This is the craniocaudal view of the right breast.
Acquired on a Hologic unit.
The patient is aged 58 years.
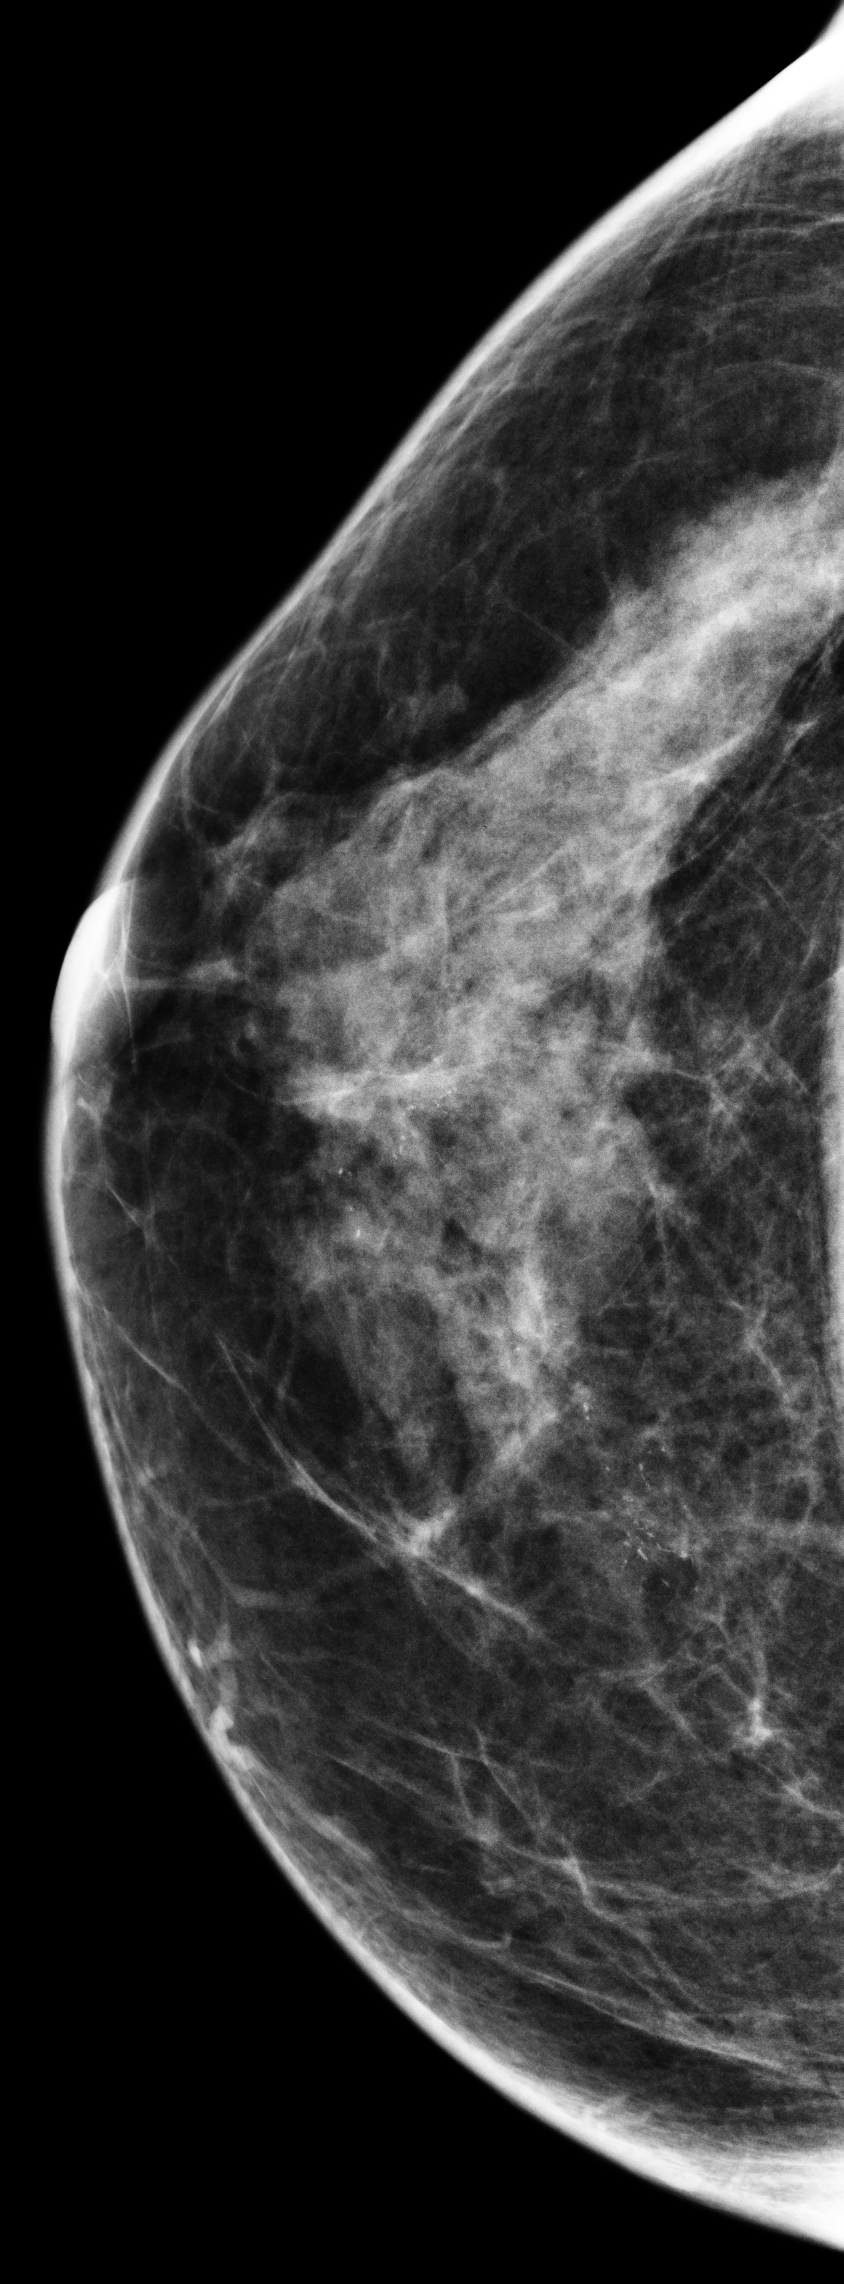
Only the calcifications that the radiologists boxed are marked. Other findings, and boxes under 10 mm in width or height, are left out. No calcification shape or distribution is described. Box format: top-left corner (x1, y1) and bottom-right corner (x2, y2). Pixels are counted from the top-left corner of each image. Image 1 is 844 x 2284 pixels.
Marked microcalcifications in image 1: {"x1": 279, "y1": 996, "x2": 484, "y2": 1226}; {"x1": 543, "y1": 1387, "x2": 734, "y2": 1616}
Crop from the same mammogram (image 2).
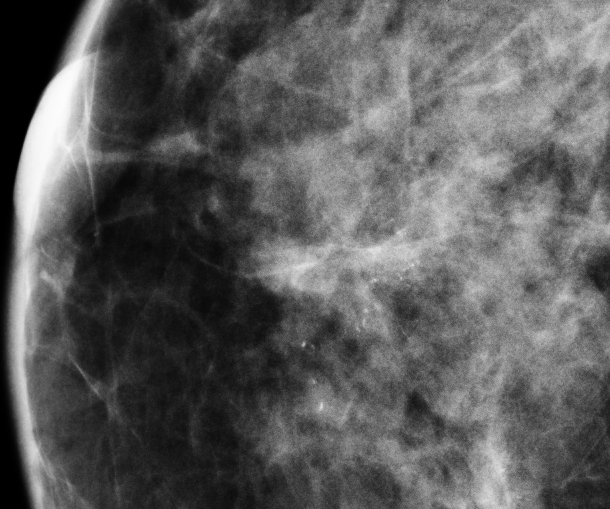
Marked microcalcifications in image 2: {"x1": 242, "y1": 169, "x2": 447, "y2": 399}
Image 2 contains the first of the boxes listed for image 1.
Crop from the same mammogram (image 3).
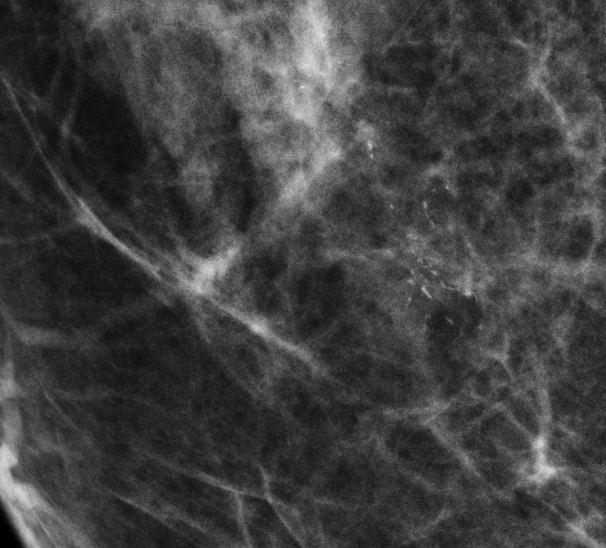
Marked microcalcifications in image 3: {"x1": 327, "y1": 125, "x2": 518, "y2": 354}
Image 3 contains the second of the boxes listed for image 1.